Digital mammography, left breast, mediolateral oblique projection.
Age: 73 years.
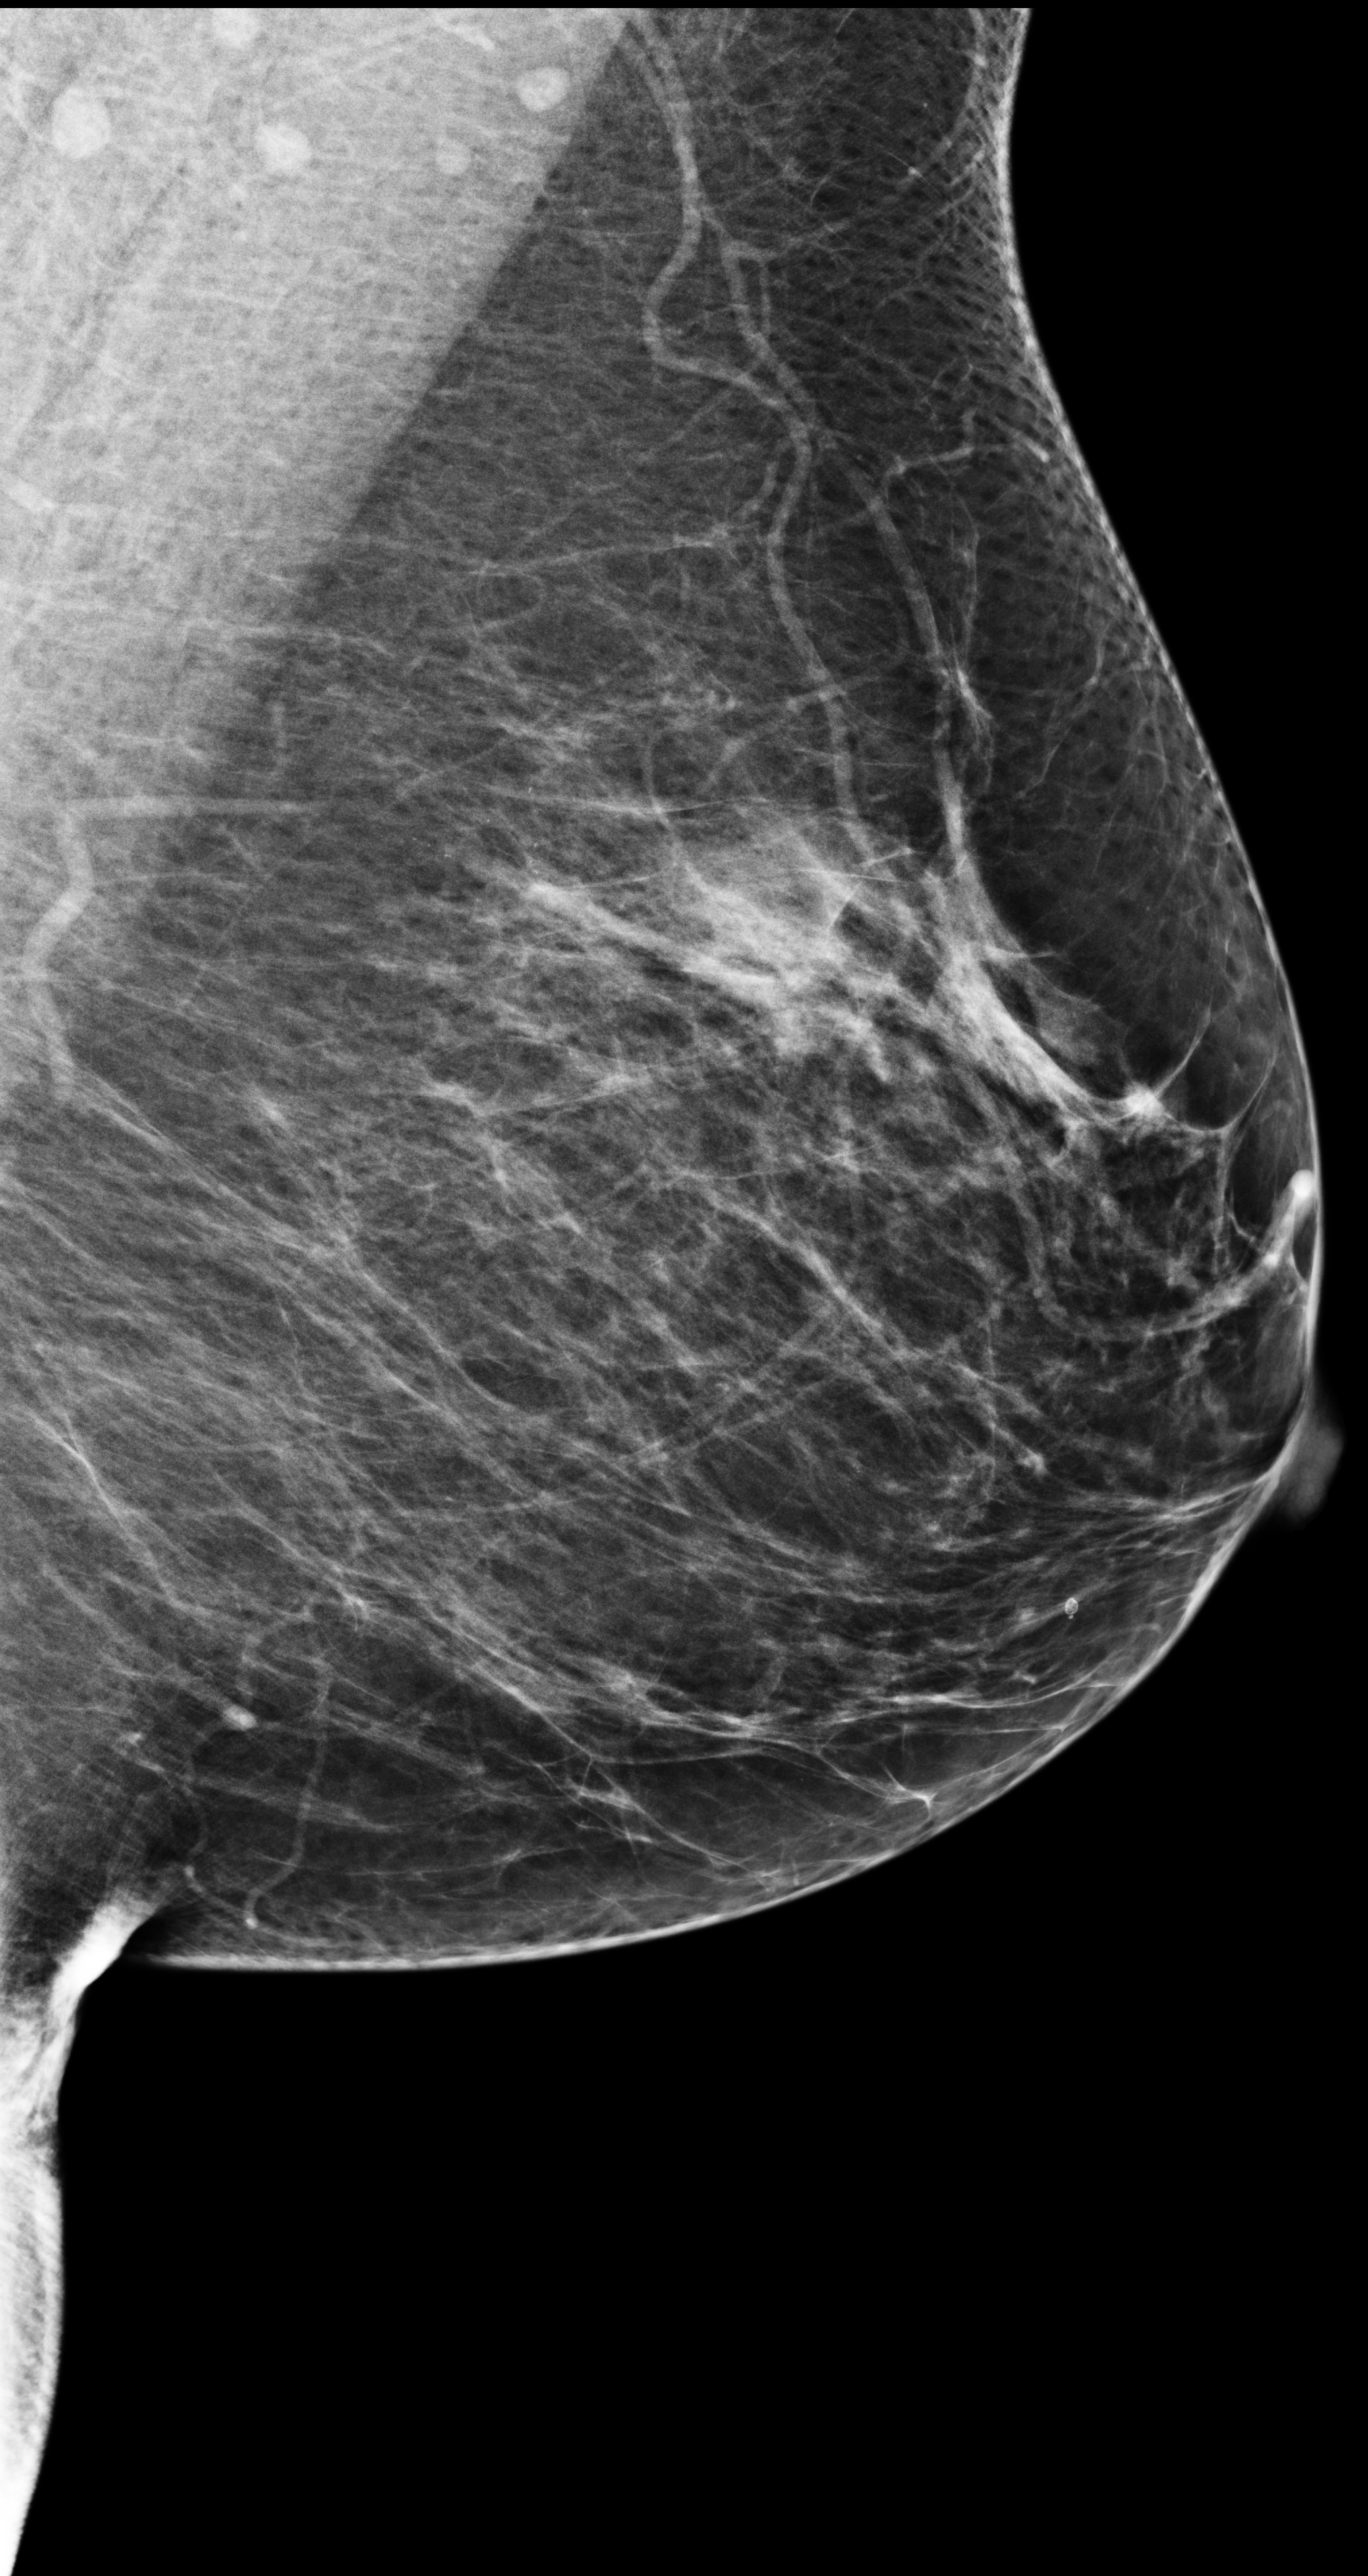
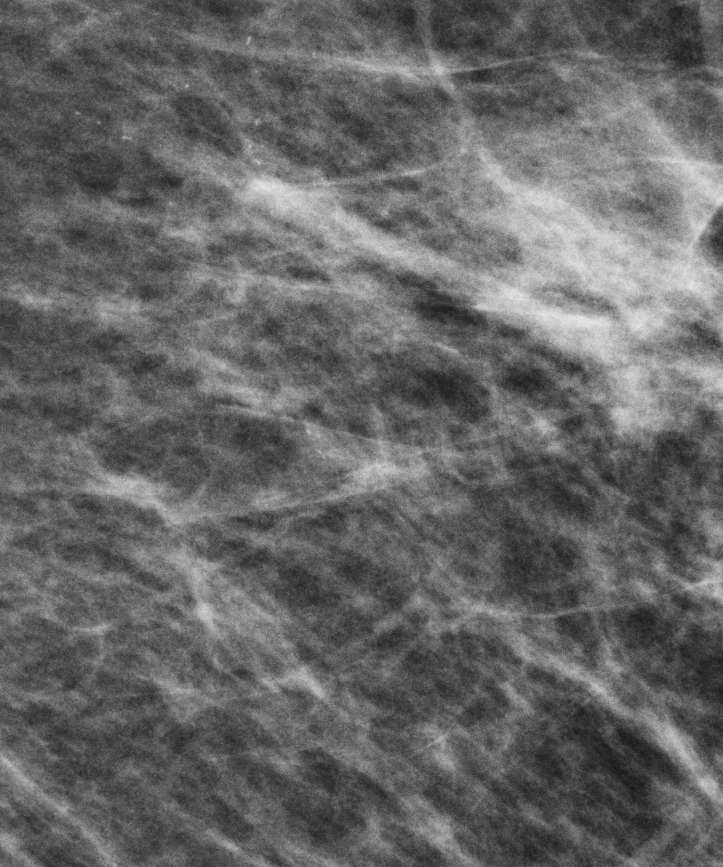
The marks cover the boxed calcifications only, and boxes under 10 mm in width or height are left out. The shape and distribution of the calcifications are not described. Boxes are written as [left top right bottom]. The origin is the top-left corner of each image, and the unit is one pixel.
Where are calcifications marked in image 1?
In image 1, one box marks calcifications, at [395 785 675 925].
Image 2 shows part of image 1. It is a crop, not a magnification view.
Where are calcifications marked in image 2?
Marked in image 2: calcifications, at [49 33 464 241].